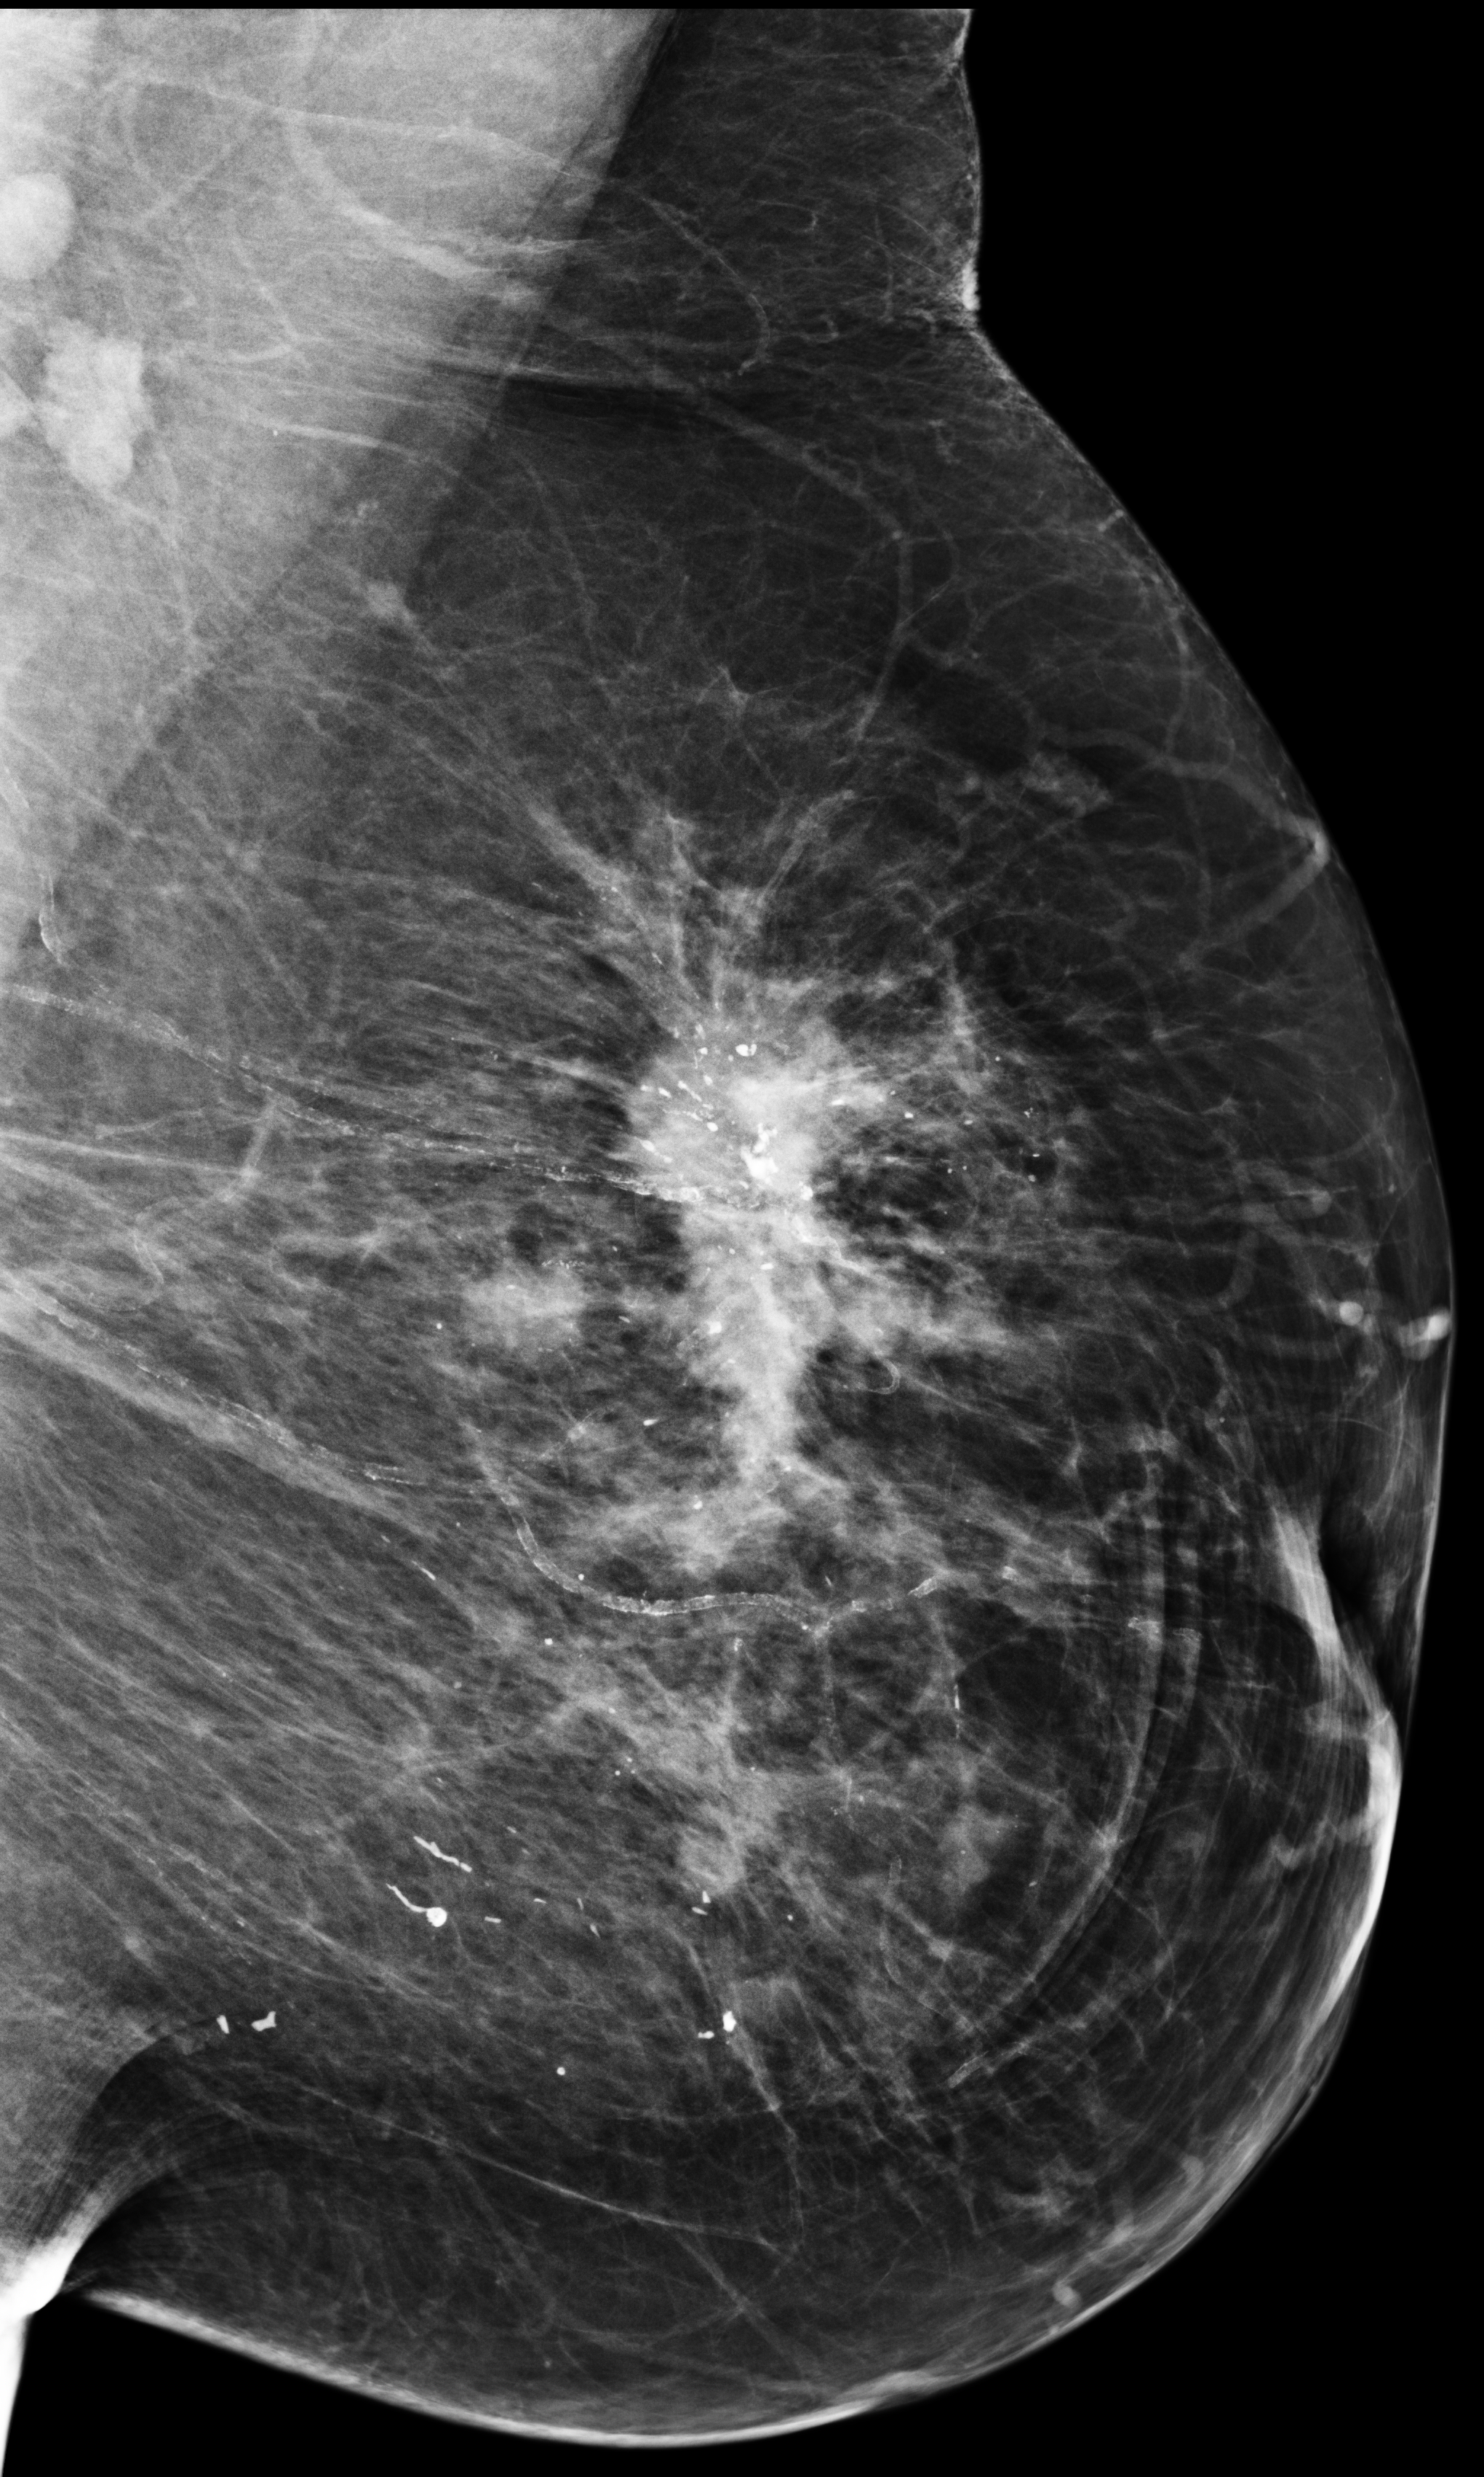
This is the MLO view of the left breast.
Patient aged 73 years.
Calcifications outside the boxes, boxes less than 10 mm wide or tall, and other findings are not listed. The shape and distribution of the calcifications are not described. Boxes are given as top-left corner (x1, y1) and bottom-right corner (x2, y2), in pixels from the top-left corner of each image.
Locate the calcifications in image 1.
Calcifications are marked in image 1 (two boxes): {"x1": 445, "y1": 1244, "x2": 603, "y2": 1382} and {"x1": 595, "y1": 902, "x2": 1035, "y2": 1498}.
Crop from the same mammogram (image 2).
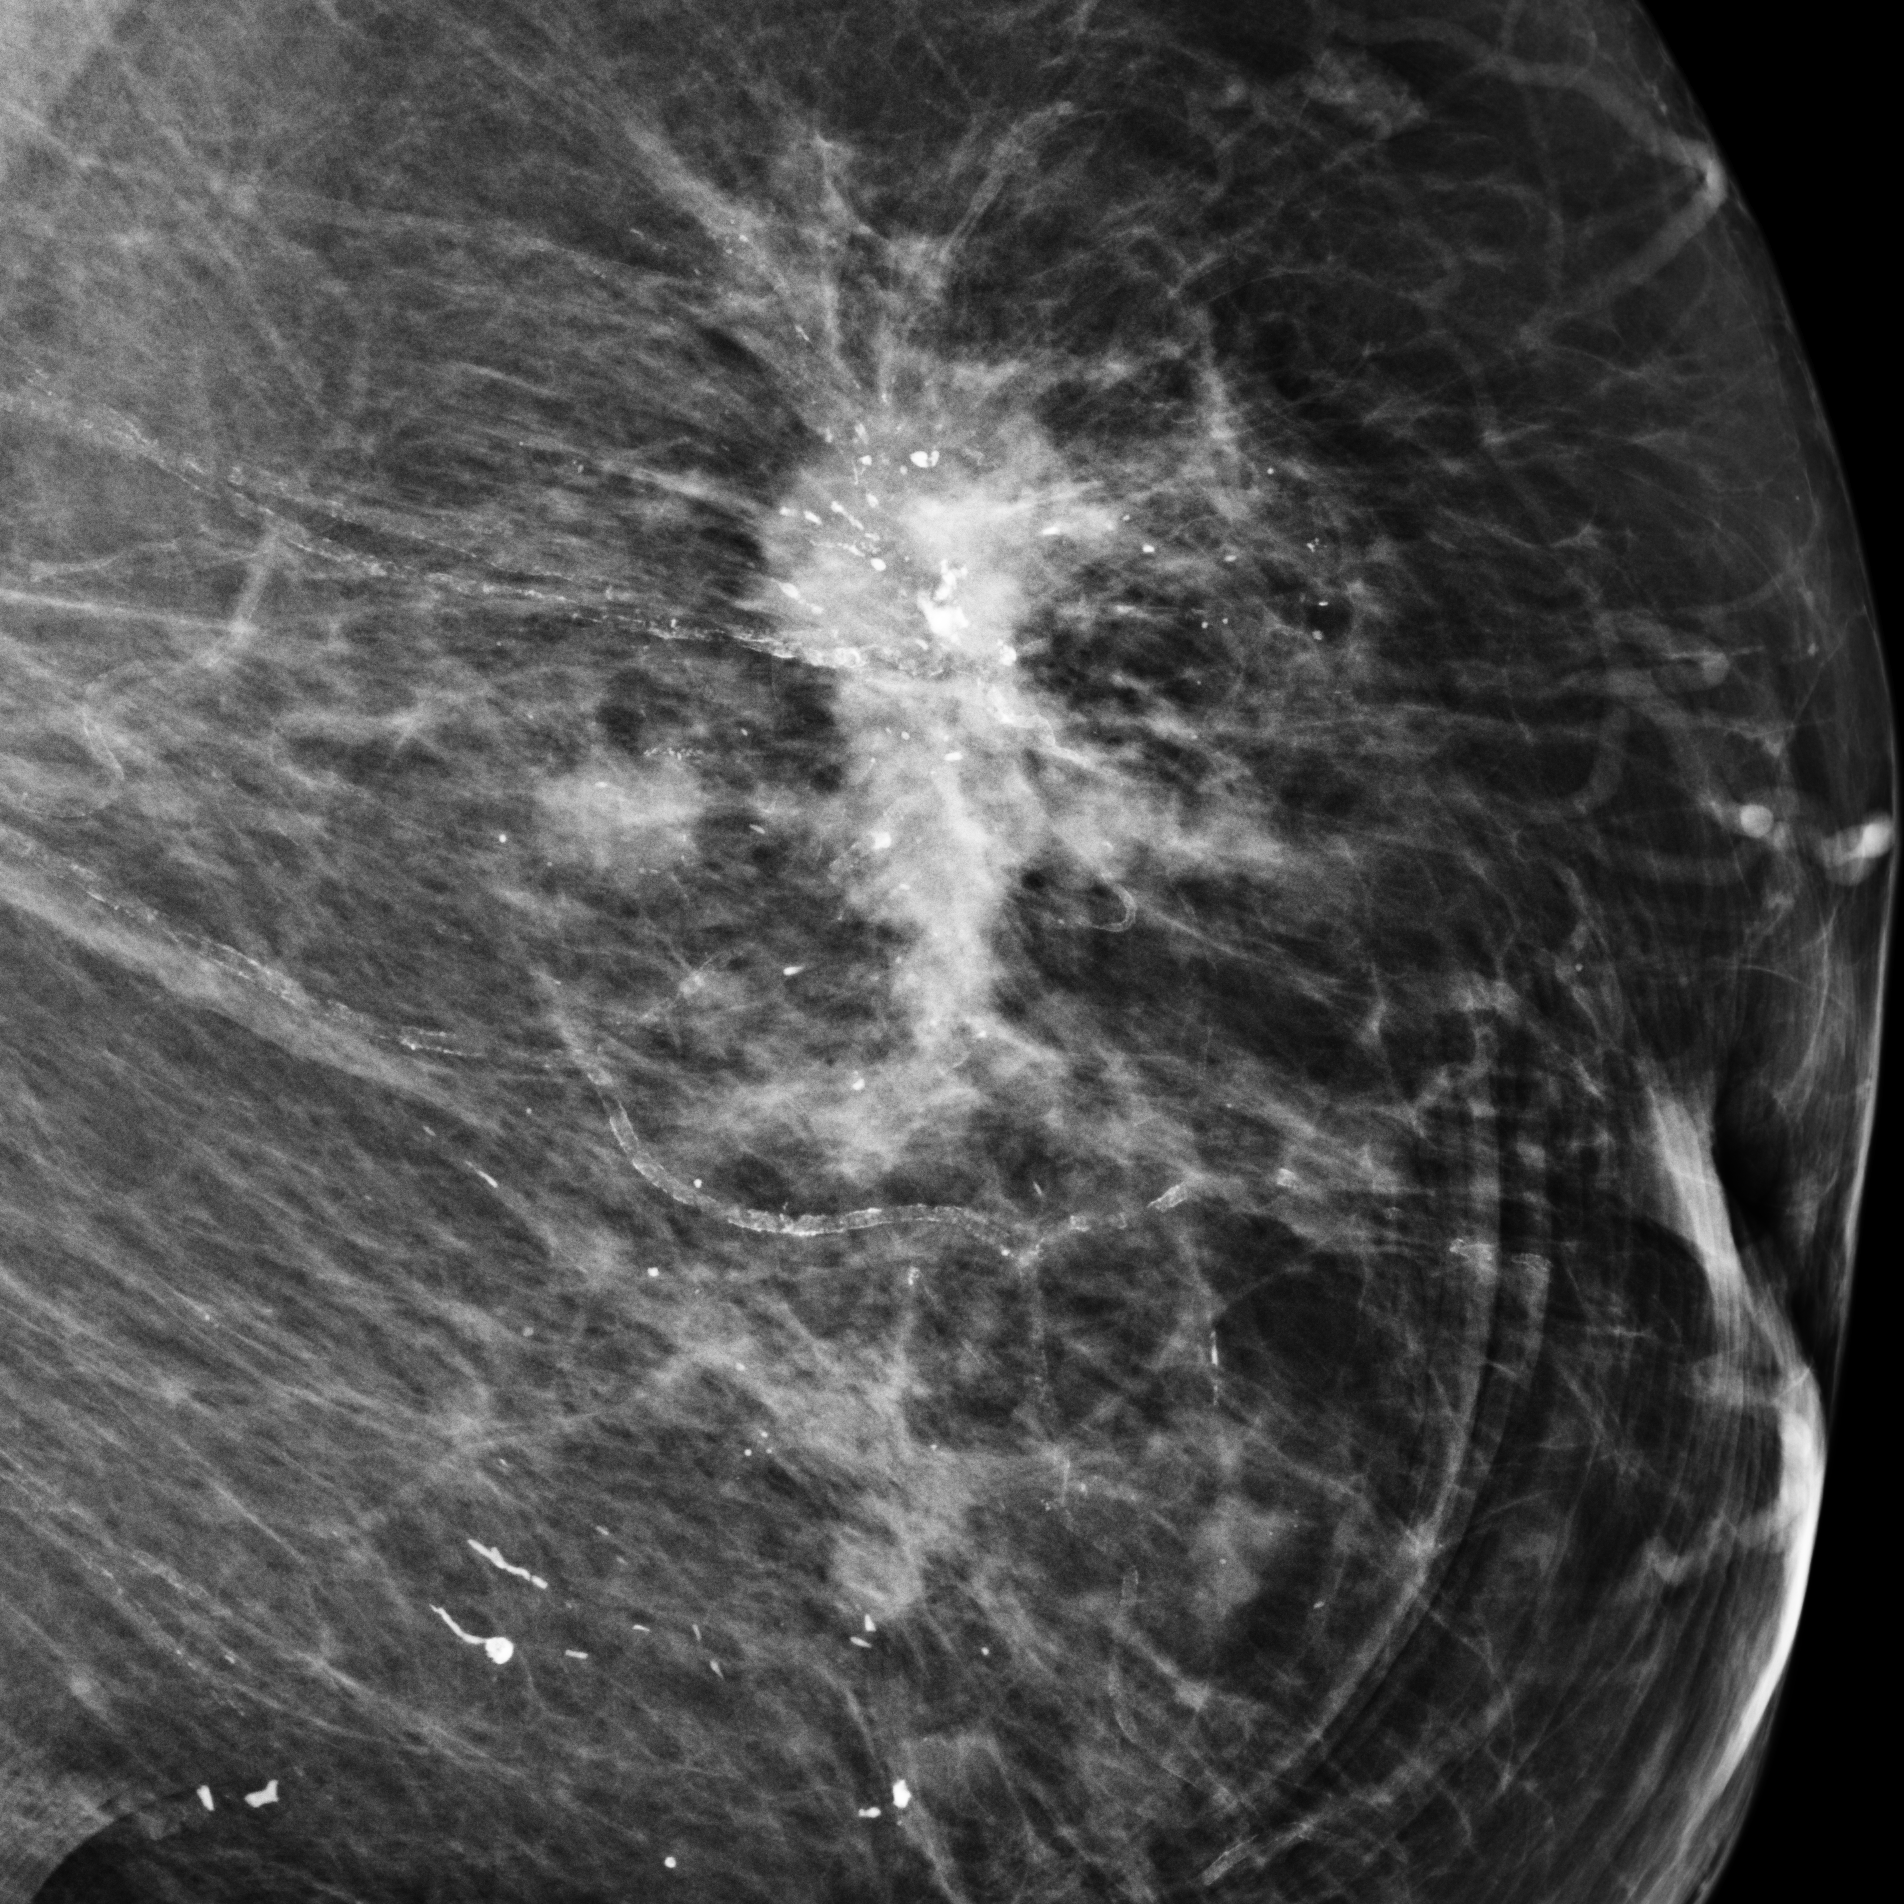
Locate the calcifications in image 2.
The radiologists marked calcifications in image 2: {"x1": 511, "y1": 725, "x2": 728, "y2": 915} and {"x1": 717, "y1": 255, "x2": 1322, "y2": 1075}.